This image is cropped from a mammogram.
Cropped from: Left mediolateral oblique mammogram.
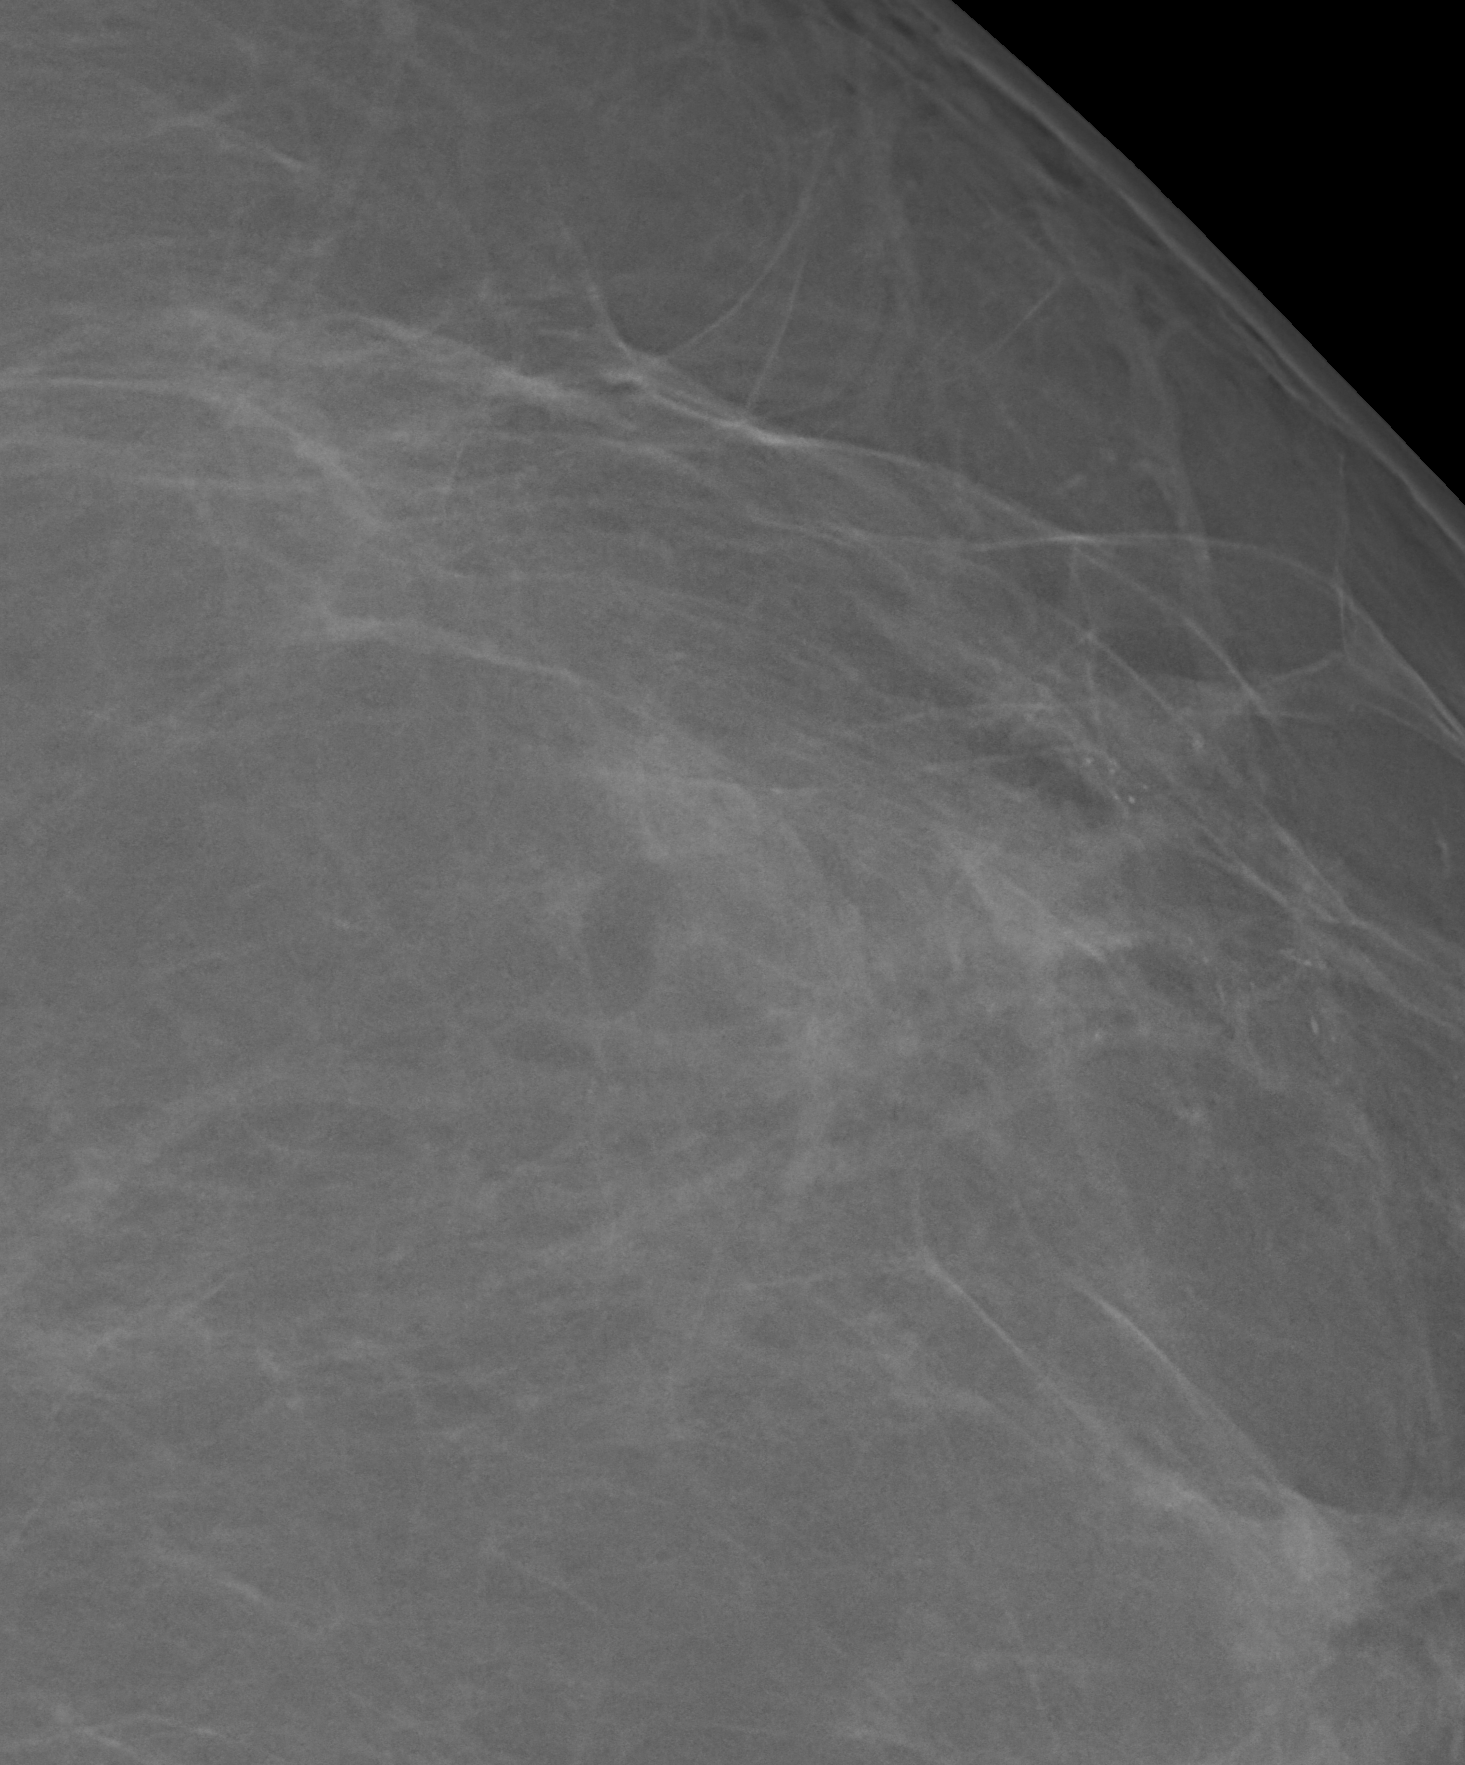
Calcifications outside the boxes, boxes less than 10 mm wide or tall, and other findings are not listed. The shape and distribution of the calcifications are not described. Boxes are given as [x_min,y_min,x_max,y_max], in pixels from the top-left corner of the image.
{"finding": "calcifications", "boxes": [[934,653,1409,1095]]}